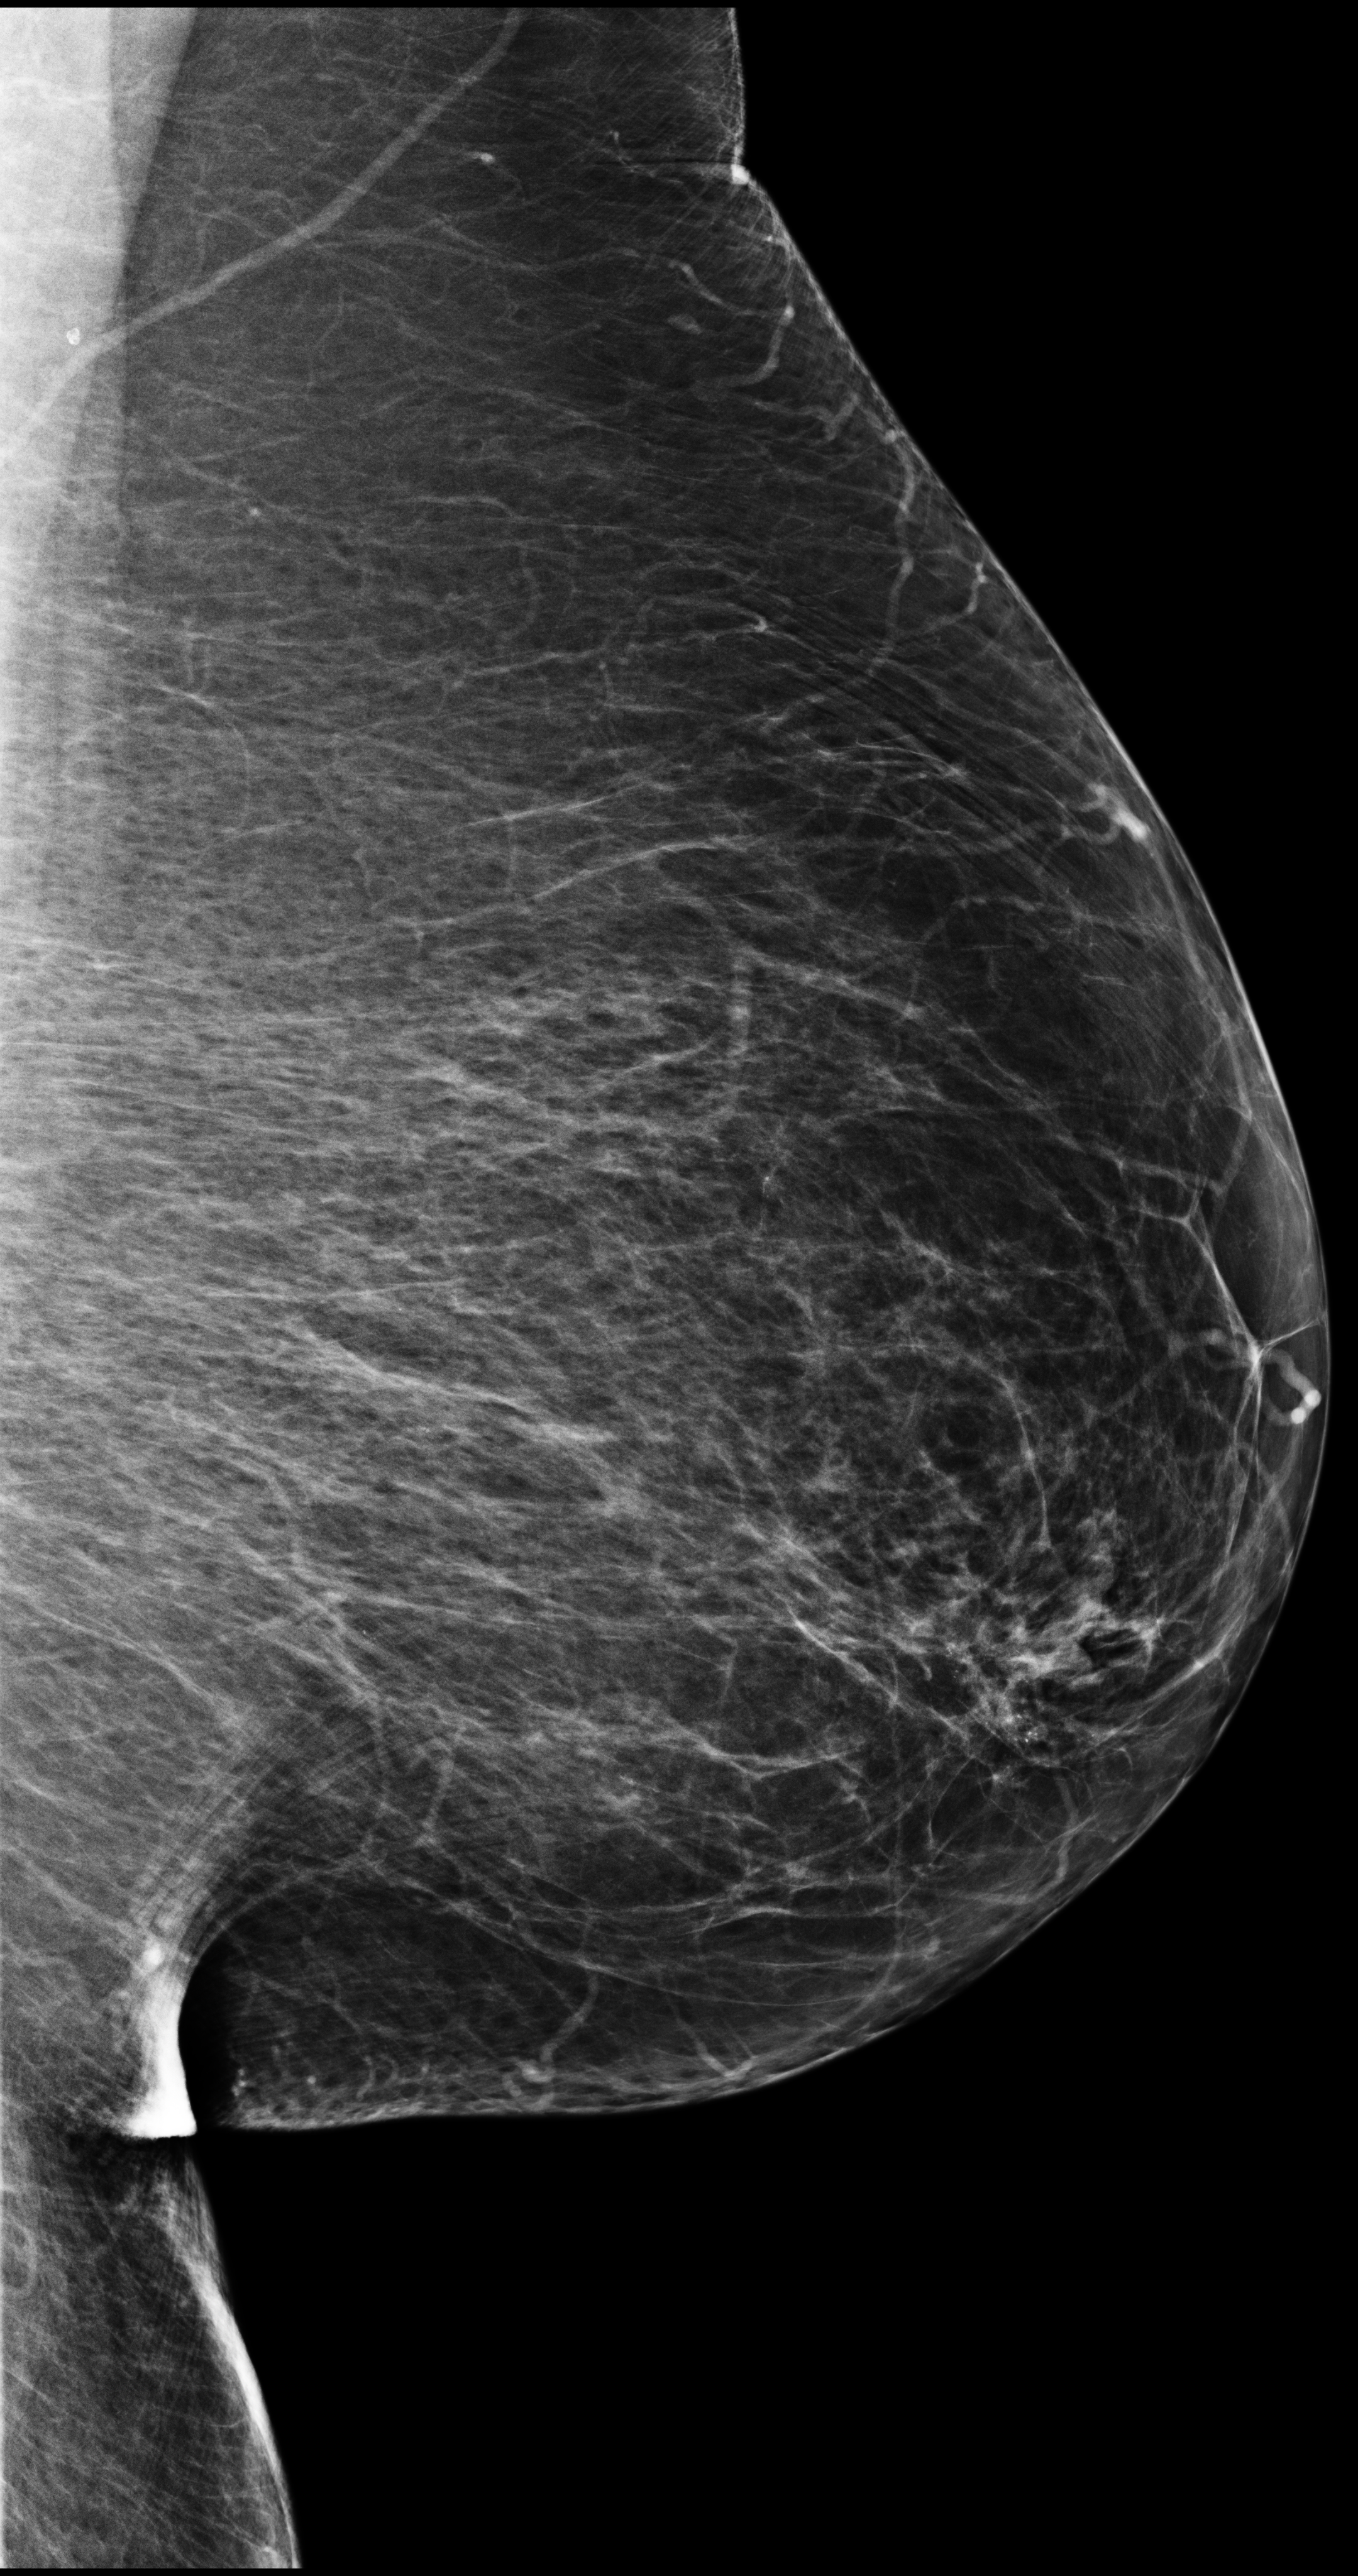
MLO view, left breast, digital mammogram.
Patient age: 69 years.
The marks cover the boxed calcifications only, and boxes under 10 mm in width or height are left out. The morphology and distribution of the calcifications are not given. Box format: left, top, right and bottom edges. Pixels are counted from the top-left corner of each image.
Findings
Calcifications are marked in image 1 (two boxes): (left=715, top=1140, right=842, bottom=1240) and (left=900, top=1604, right=1134, bottom=1796).
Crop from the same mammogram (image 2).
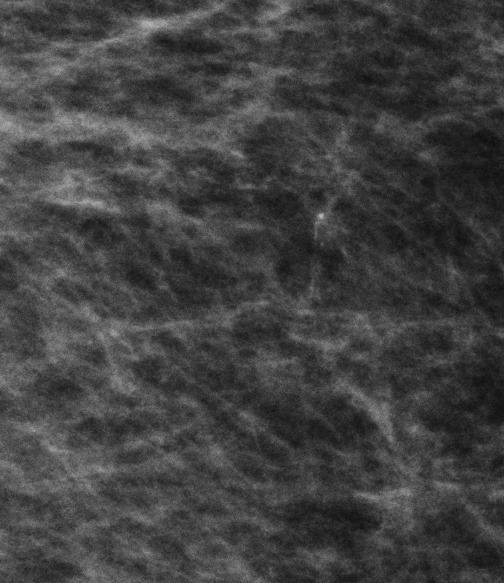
Within this crop (image 2) the box around the marked calcifications lies at (left=239, top=155, right=441, bottom=313).
Image 2 contains the first of the boxes listed for image 1.
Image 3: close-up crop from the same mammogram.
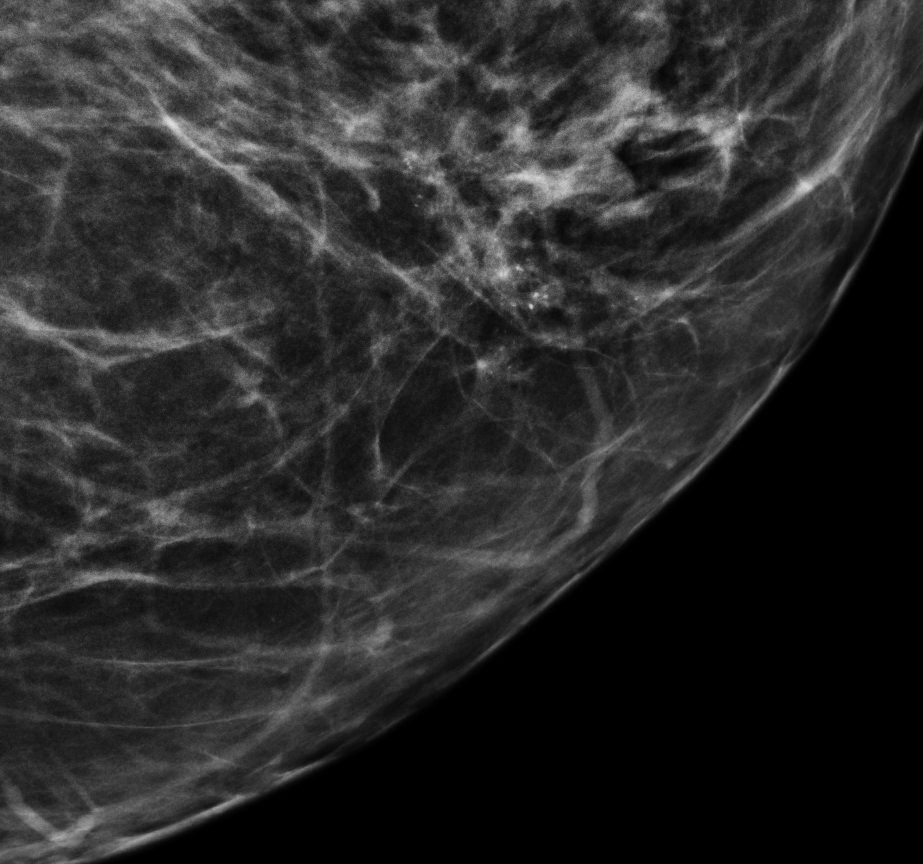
In image 3, the box around the marked calcifications lies at (left=330, top=90, right=702, bottom=395).
Image 3 contains the second of the boxes listed for image 1.